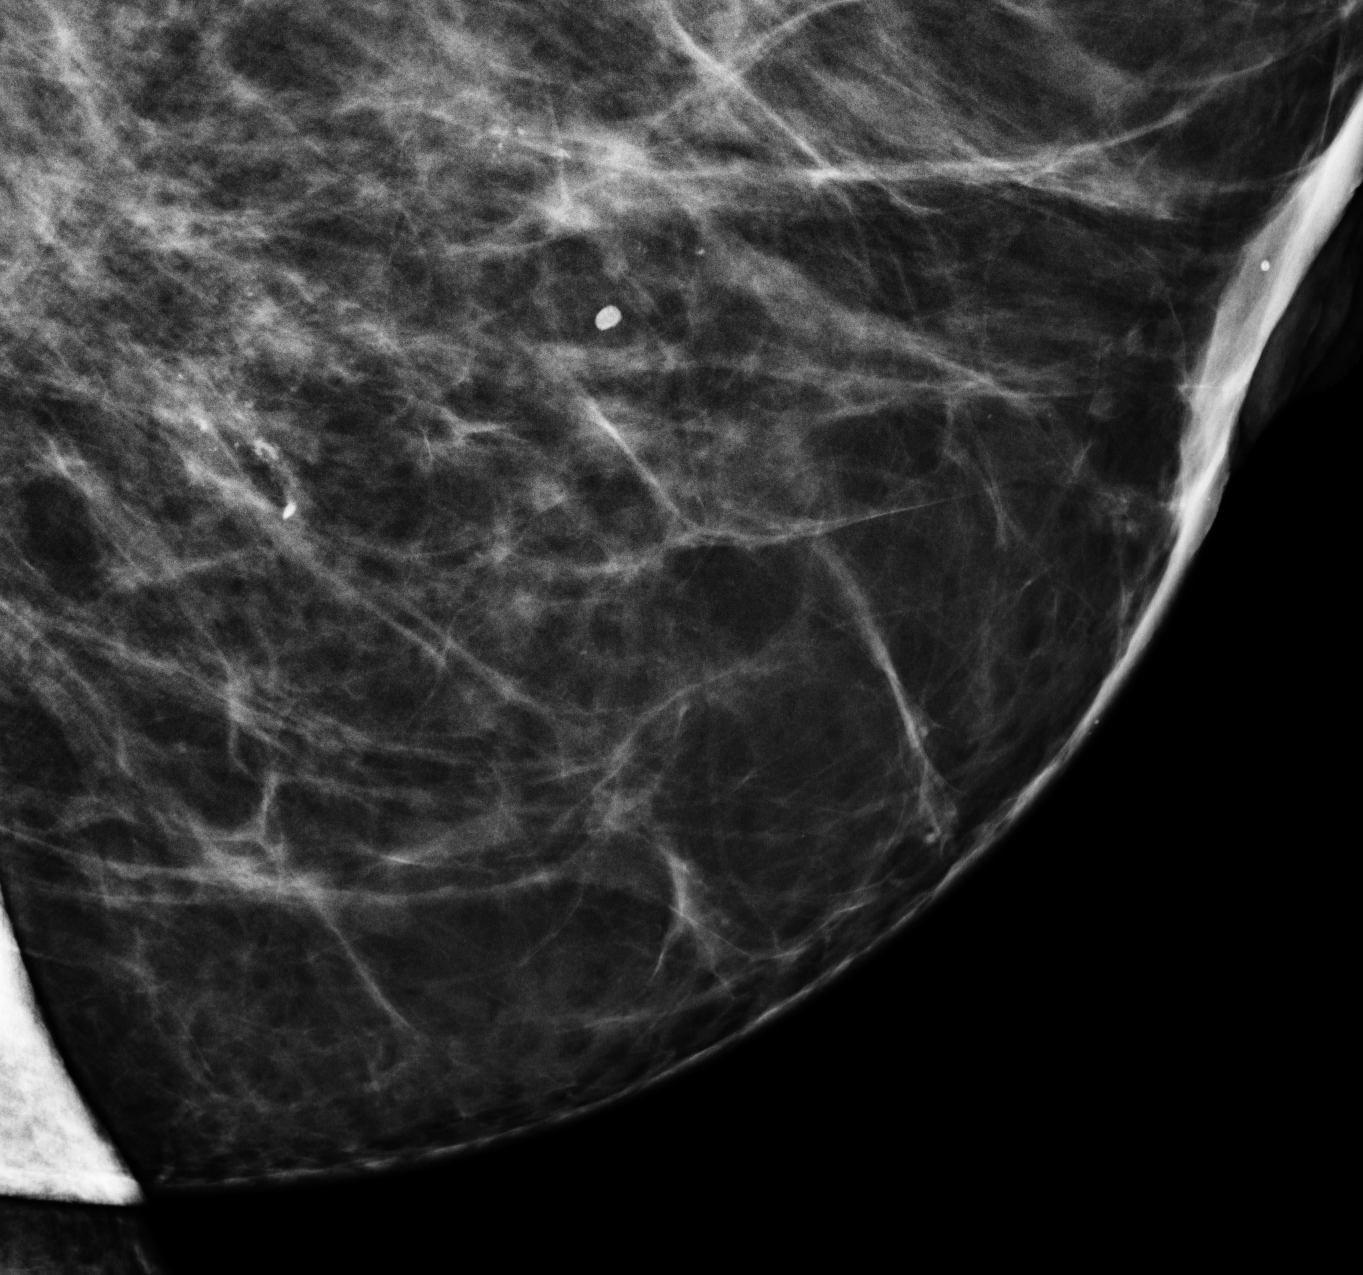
Part of a mammogram, cropped from the full view.
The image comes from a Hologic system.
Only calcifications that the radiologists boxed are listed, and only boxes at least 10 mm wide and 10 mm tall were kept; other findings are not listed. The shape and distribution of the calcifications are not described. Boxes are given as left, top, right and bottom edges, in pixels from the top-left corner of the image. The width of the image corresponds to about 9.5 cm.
The radiologists marked calcifications: {"left": 112, "top": 243, "right": 429, "bottom": 545} and {"left": 404, "top": 56, "right": 662, "bottom": 201}.
Size of the boxes: about 22 x 21 mm and 18 x 10 mm (width x height).